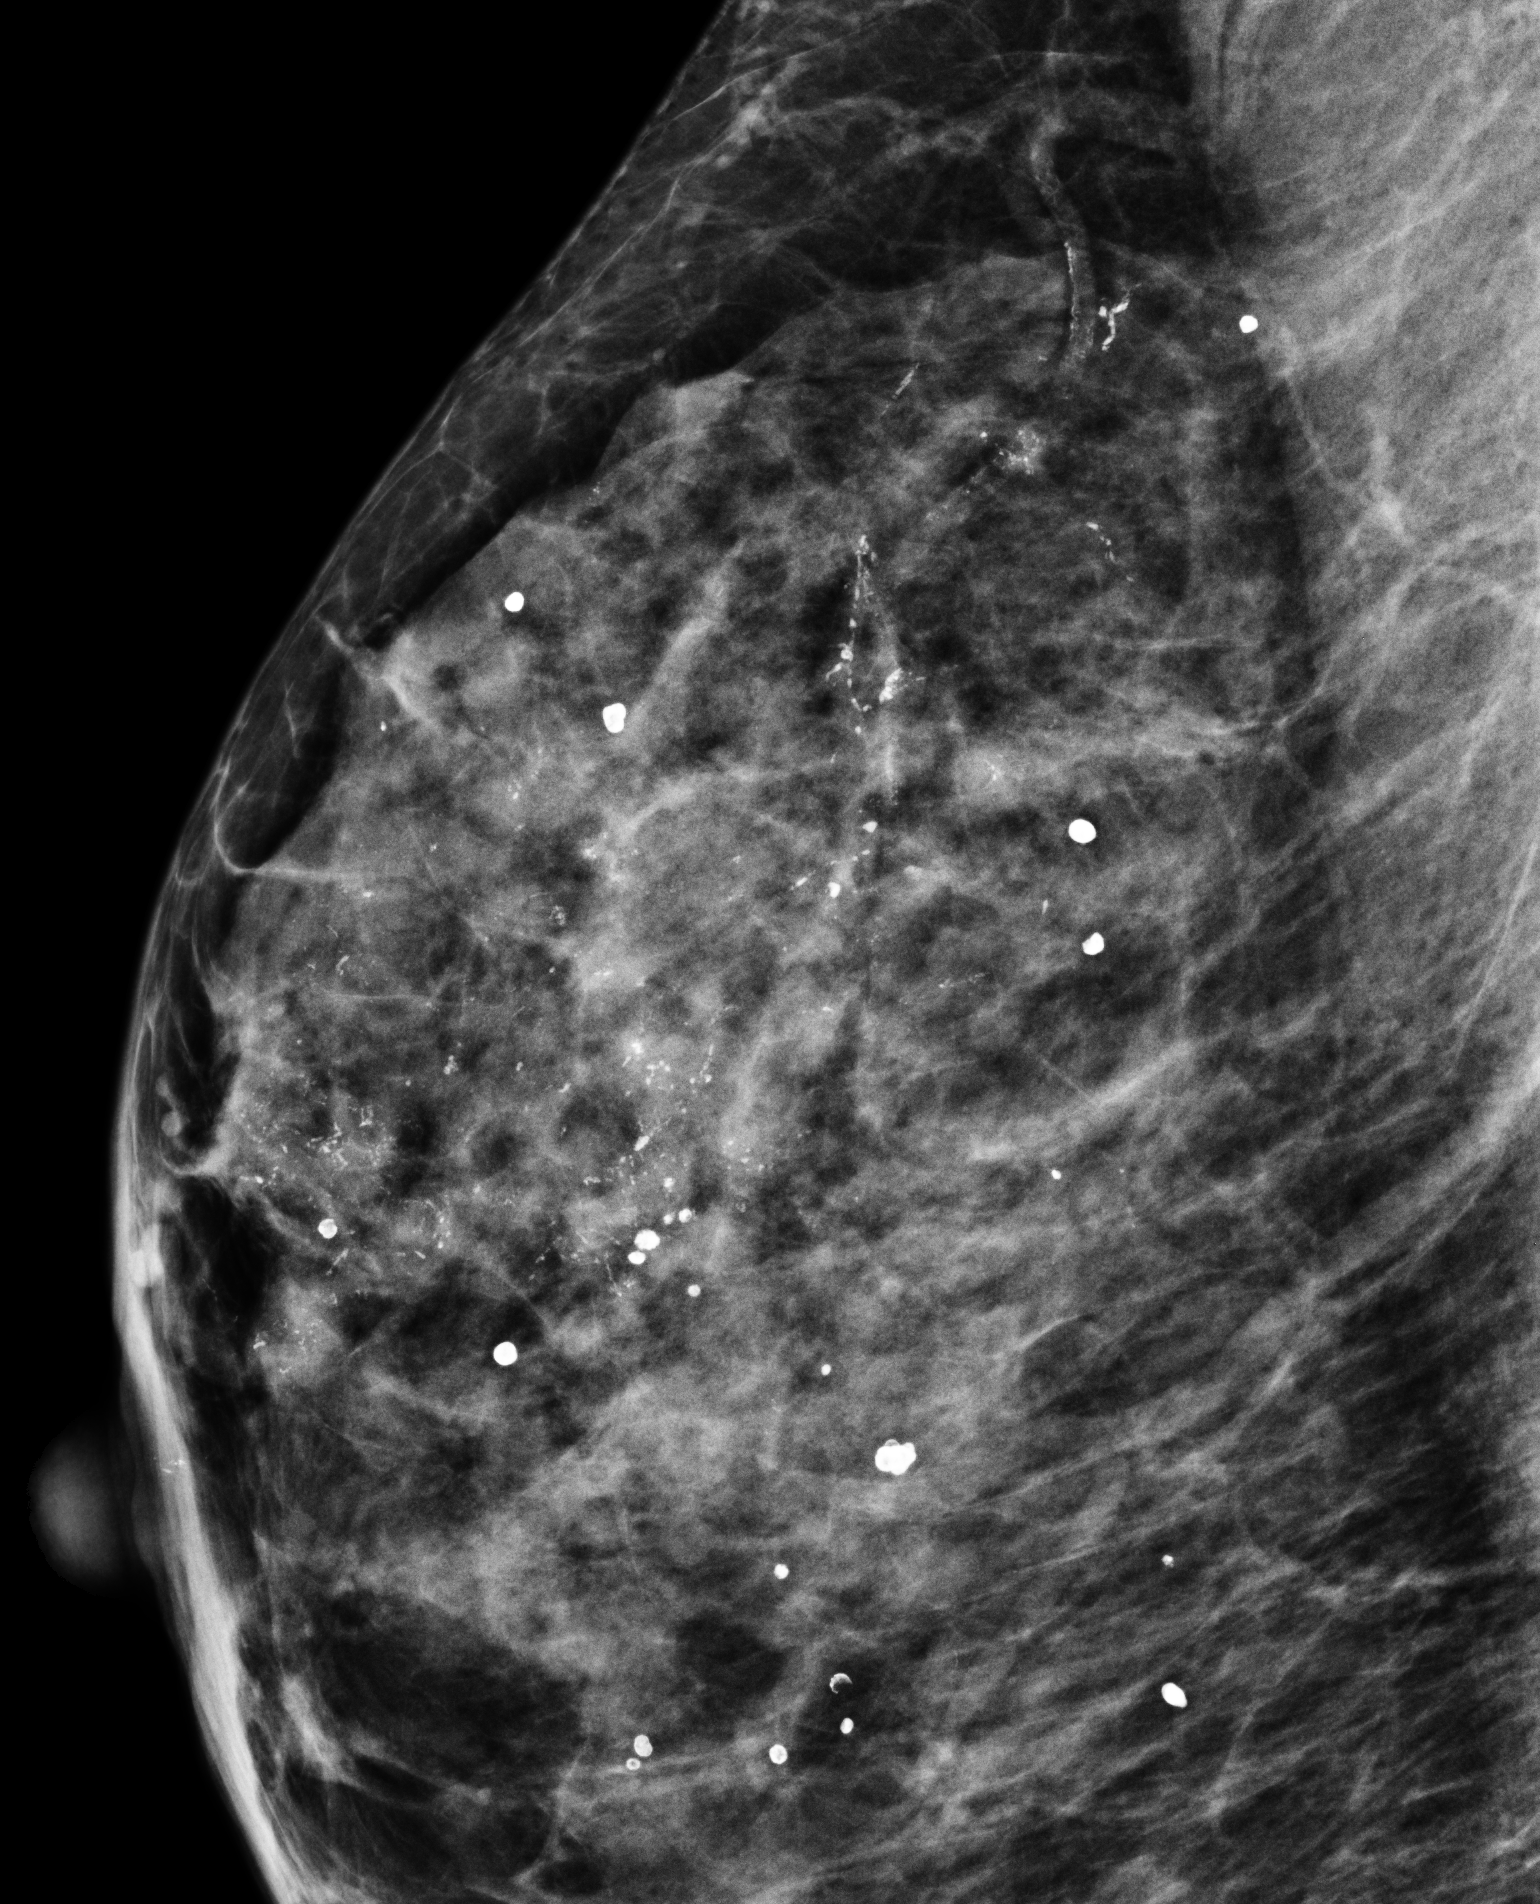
Part of a mammogram, cropped from the full view.
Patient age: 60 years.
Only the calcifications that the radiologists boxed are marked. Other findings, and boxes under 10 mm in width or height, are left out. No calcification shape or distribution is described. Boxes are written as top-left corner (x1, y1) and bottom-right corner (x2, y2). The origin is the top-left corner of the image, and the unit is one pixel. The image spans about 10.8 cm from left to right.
Marked: microcalcifications, at {"x1": 130, "y1": 288, "x2": 1147, "y2": 1493}.
The box measures about 71 x 84 mm (width x height).